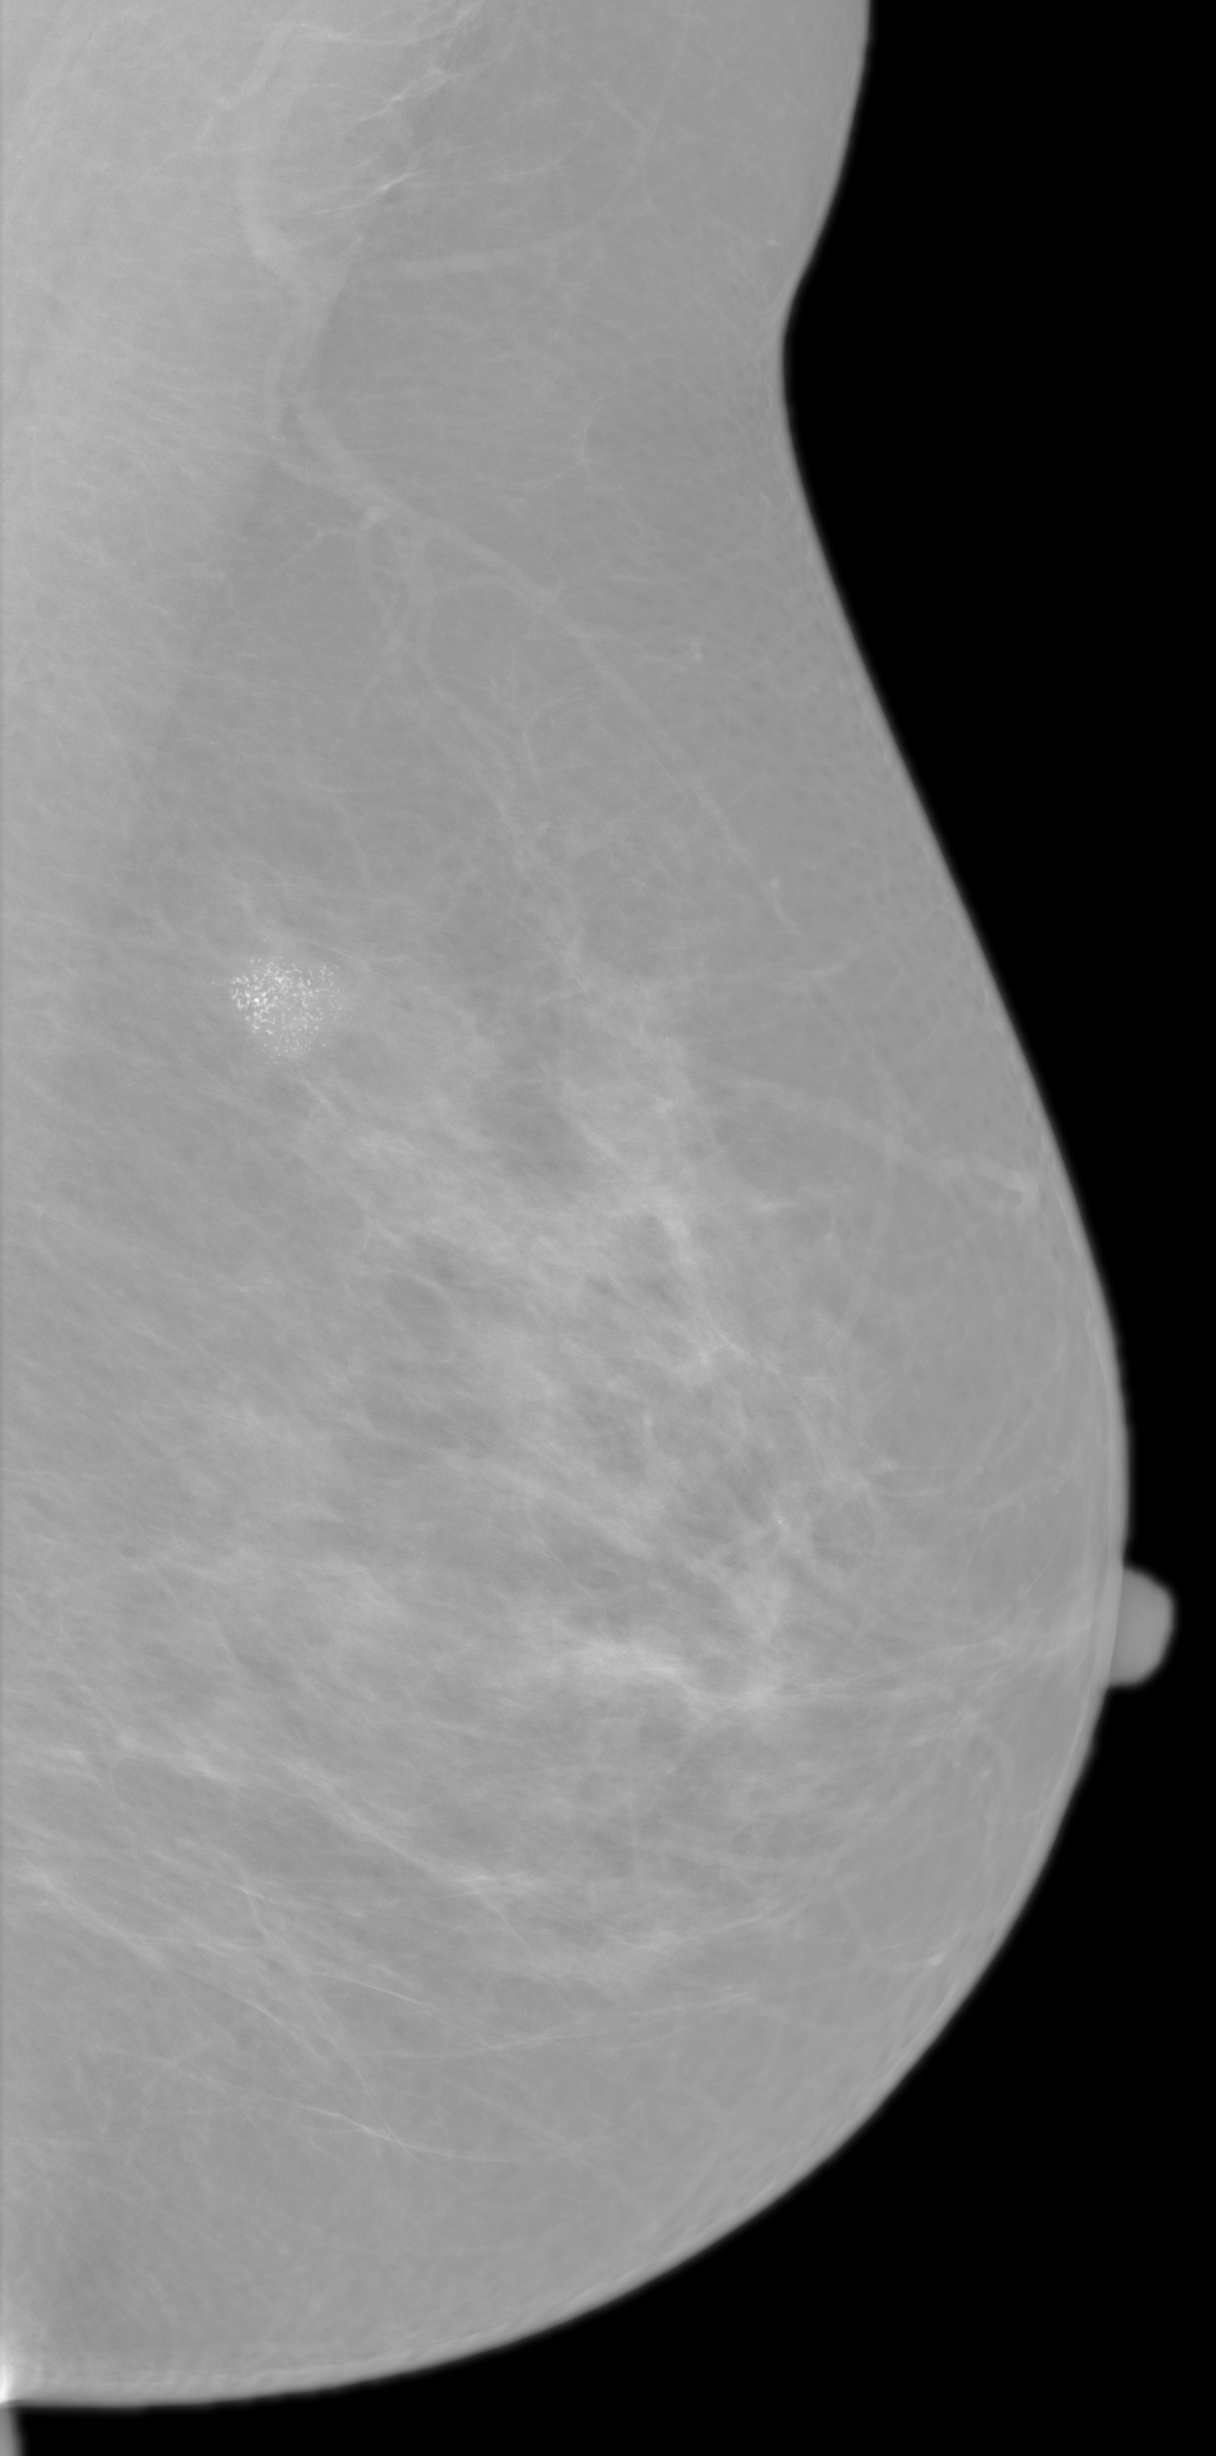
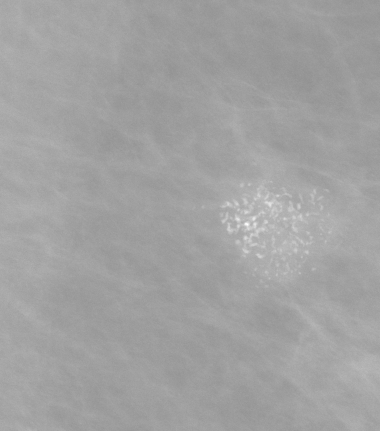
Left MLO mammogram.
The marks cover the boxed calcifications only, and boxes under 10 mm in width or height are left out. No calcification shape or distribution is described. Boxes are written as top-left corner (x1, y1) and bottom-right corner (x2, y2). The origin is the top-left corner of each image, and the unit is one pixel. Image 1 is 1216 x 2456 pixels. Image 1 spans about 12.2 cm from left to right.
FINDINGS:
Marked in image 1: microcalcifications, at {"x1": 222, "y1": 955, "x2": 347, "y2": 1067}.
Size of the box: about 12 x 11 mm (width x height).
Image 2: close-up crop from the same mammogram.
The marked calcifications lie within {"x1": 212, "y1": 179, "x2": 337, "y2": 291} in image 2.